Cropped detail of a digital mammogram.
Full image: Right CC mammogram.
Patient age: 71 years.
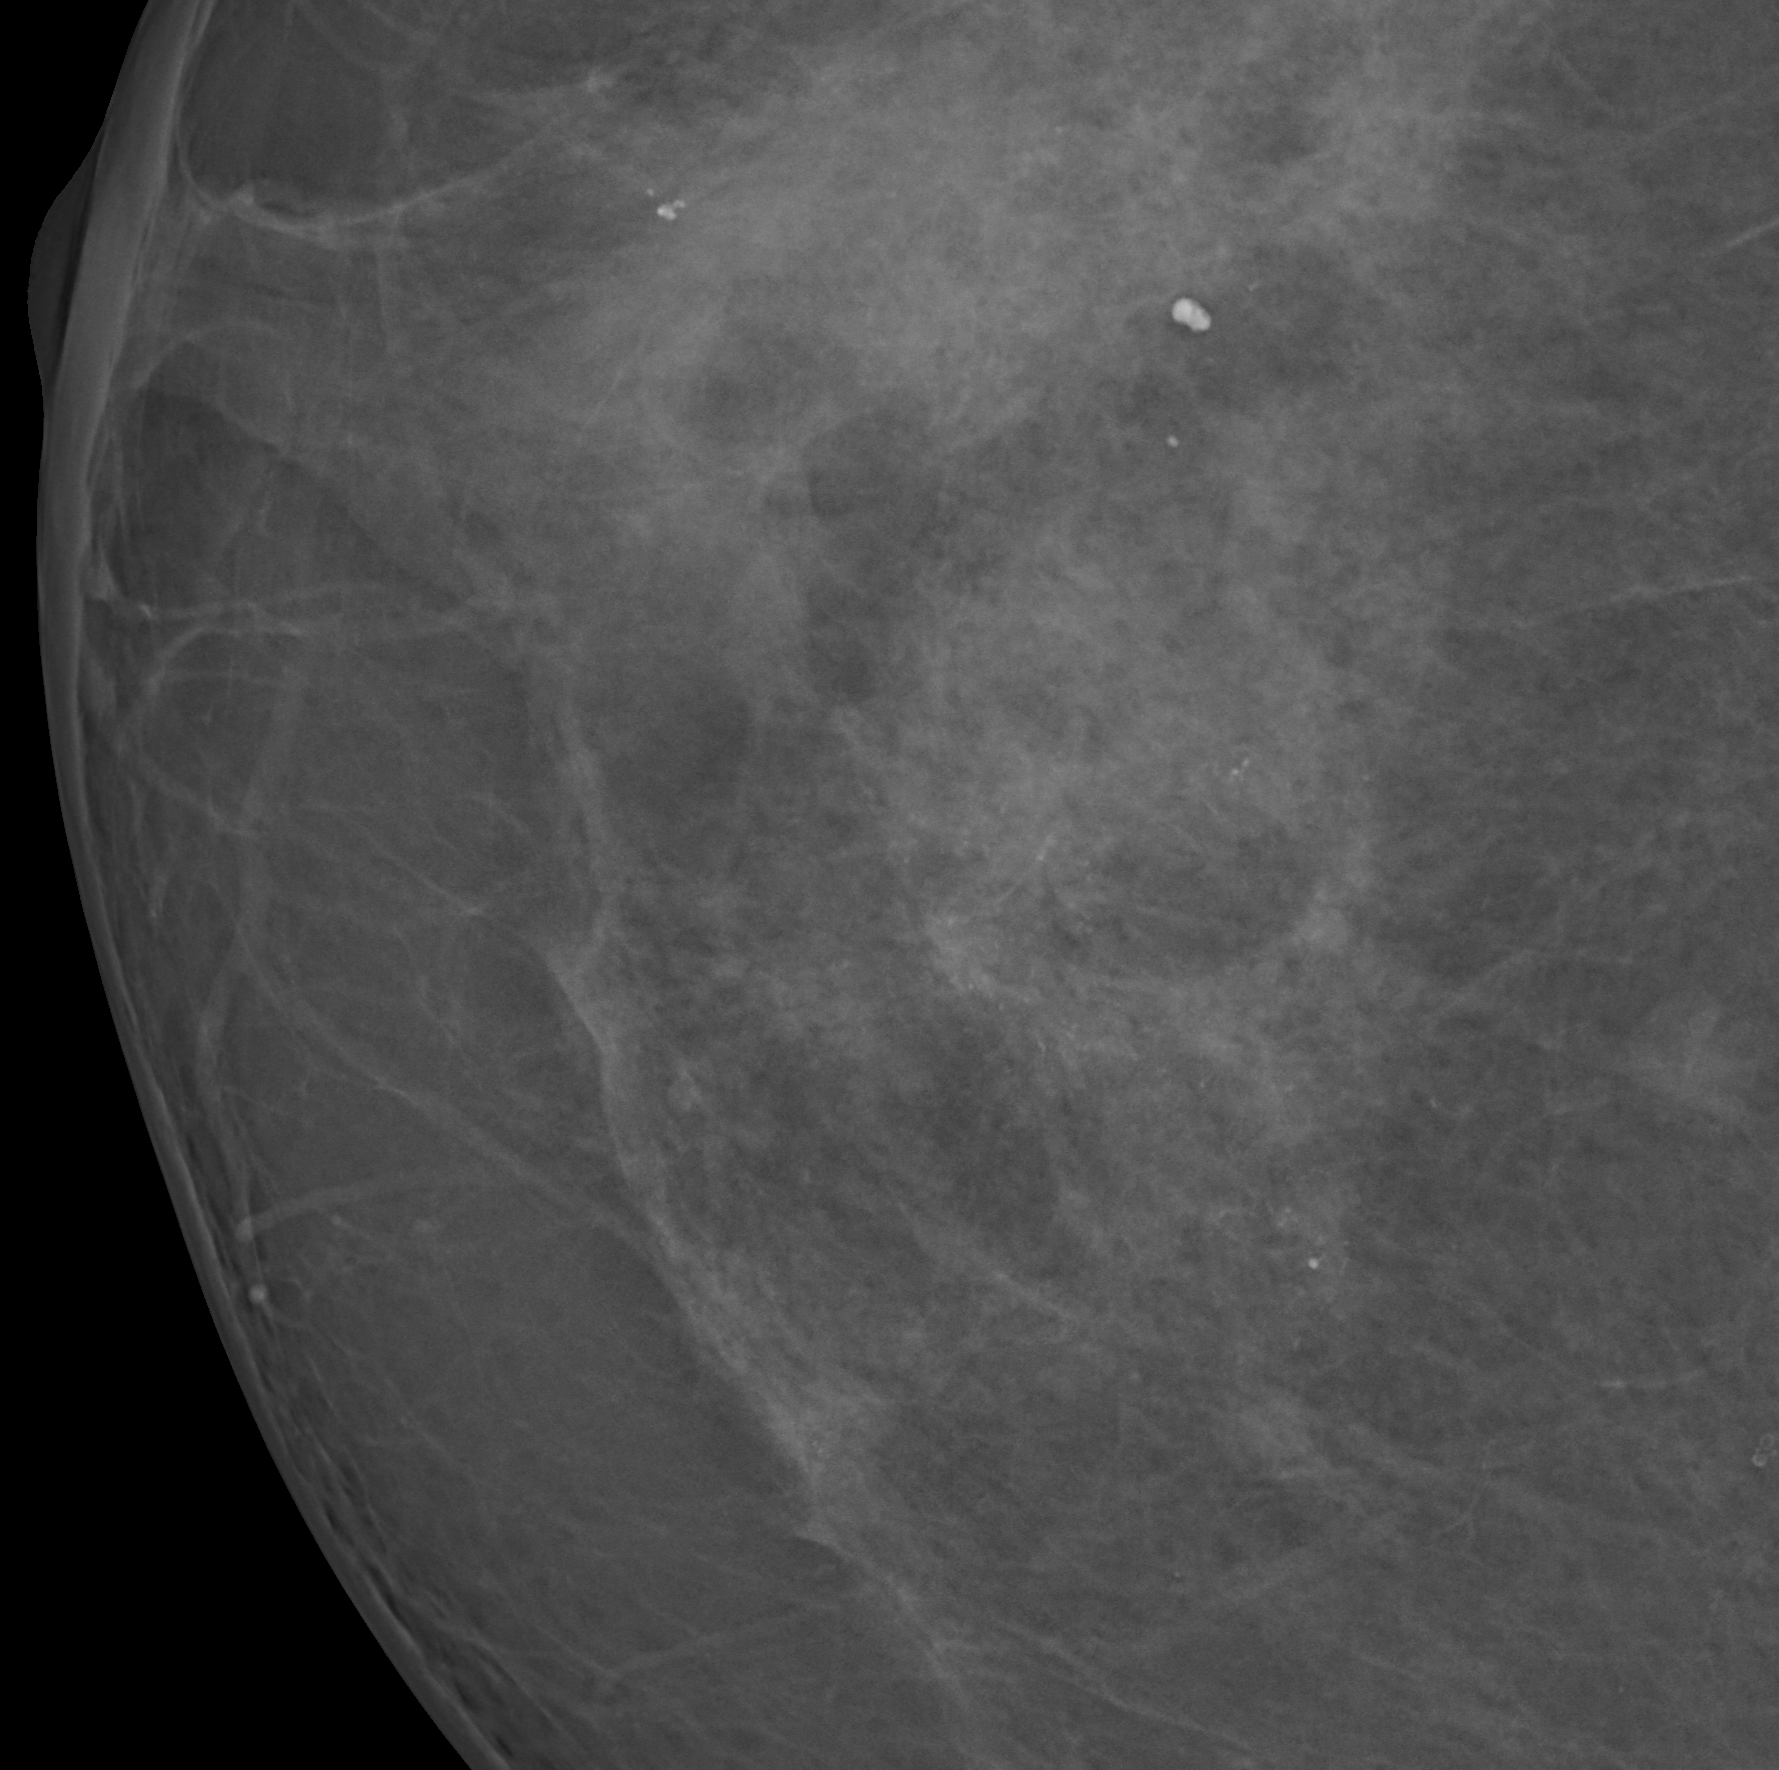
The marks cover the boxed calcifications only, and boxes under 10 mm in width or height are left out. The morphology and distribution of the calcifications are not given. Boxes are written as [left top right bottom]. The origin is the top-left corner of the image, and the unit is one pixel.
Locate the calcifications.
In the image, one box marks microcalcifications, at [881 762 1388 1297].